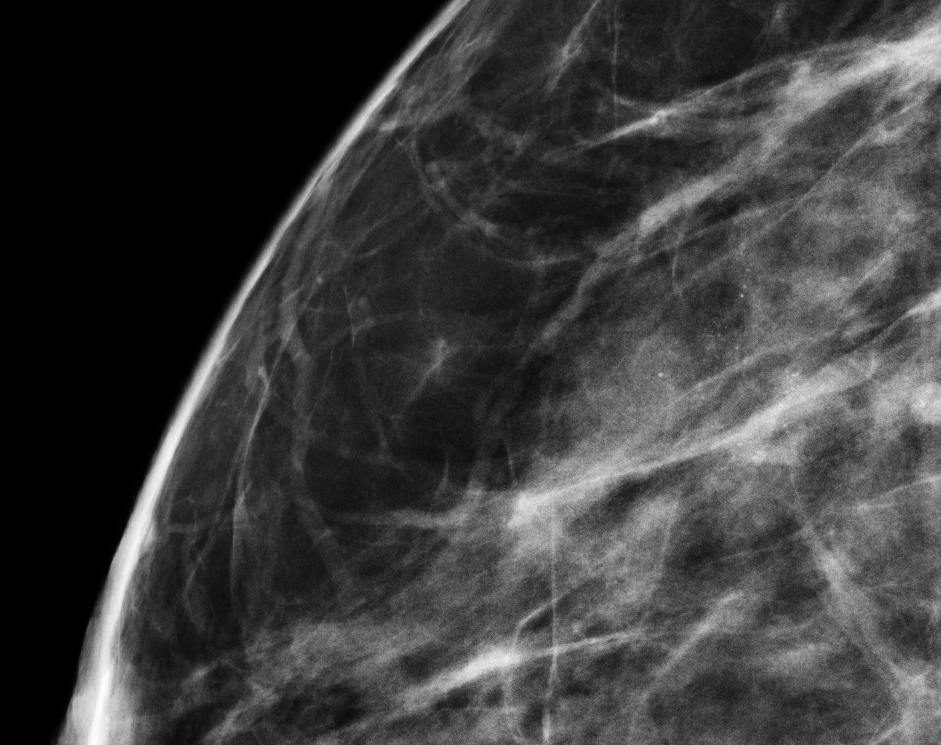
Part of a mammogram, cropped from the full view.
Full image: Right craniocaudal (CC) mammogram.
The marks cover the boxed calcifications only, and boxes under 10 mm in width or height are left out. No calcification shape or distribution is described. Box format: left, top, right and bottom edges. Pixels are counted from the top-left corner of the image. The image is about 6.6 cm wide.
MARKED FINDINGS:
In the image, one box marks calcifications, at {"left": 631, "top": 255, "right": 824, "bottom": 513}.
The box measures about 14 x 18 mm (width x height).